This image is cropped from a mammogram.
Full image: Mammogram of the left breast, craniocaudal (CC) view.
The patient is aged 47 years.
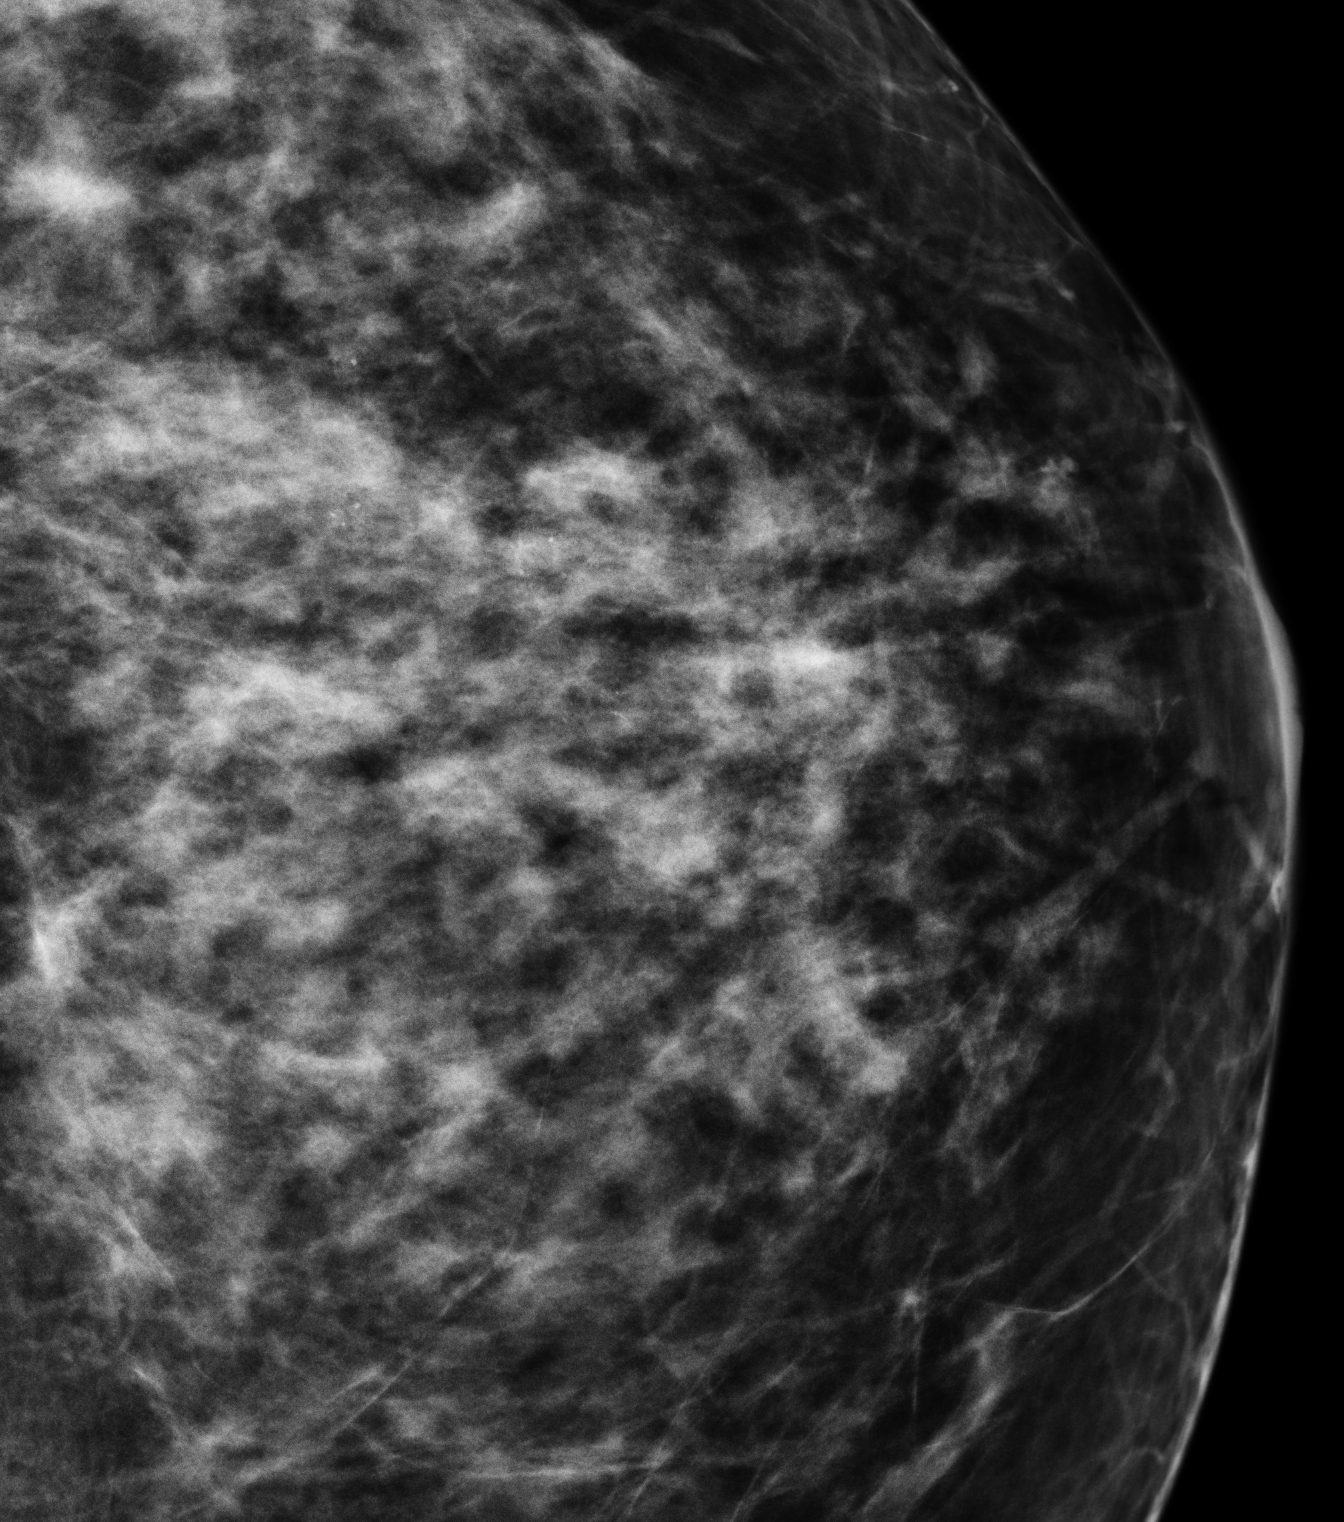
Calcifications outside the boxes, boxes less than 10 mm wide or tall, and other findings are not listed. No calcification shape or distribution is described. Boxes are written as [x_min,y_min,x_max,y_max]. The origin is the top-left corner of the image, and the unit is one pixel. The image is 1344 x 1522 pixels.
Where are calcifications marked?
The radiologists marked calcifications: [330,358,690,645].